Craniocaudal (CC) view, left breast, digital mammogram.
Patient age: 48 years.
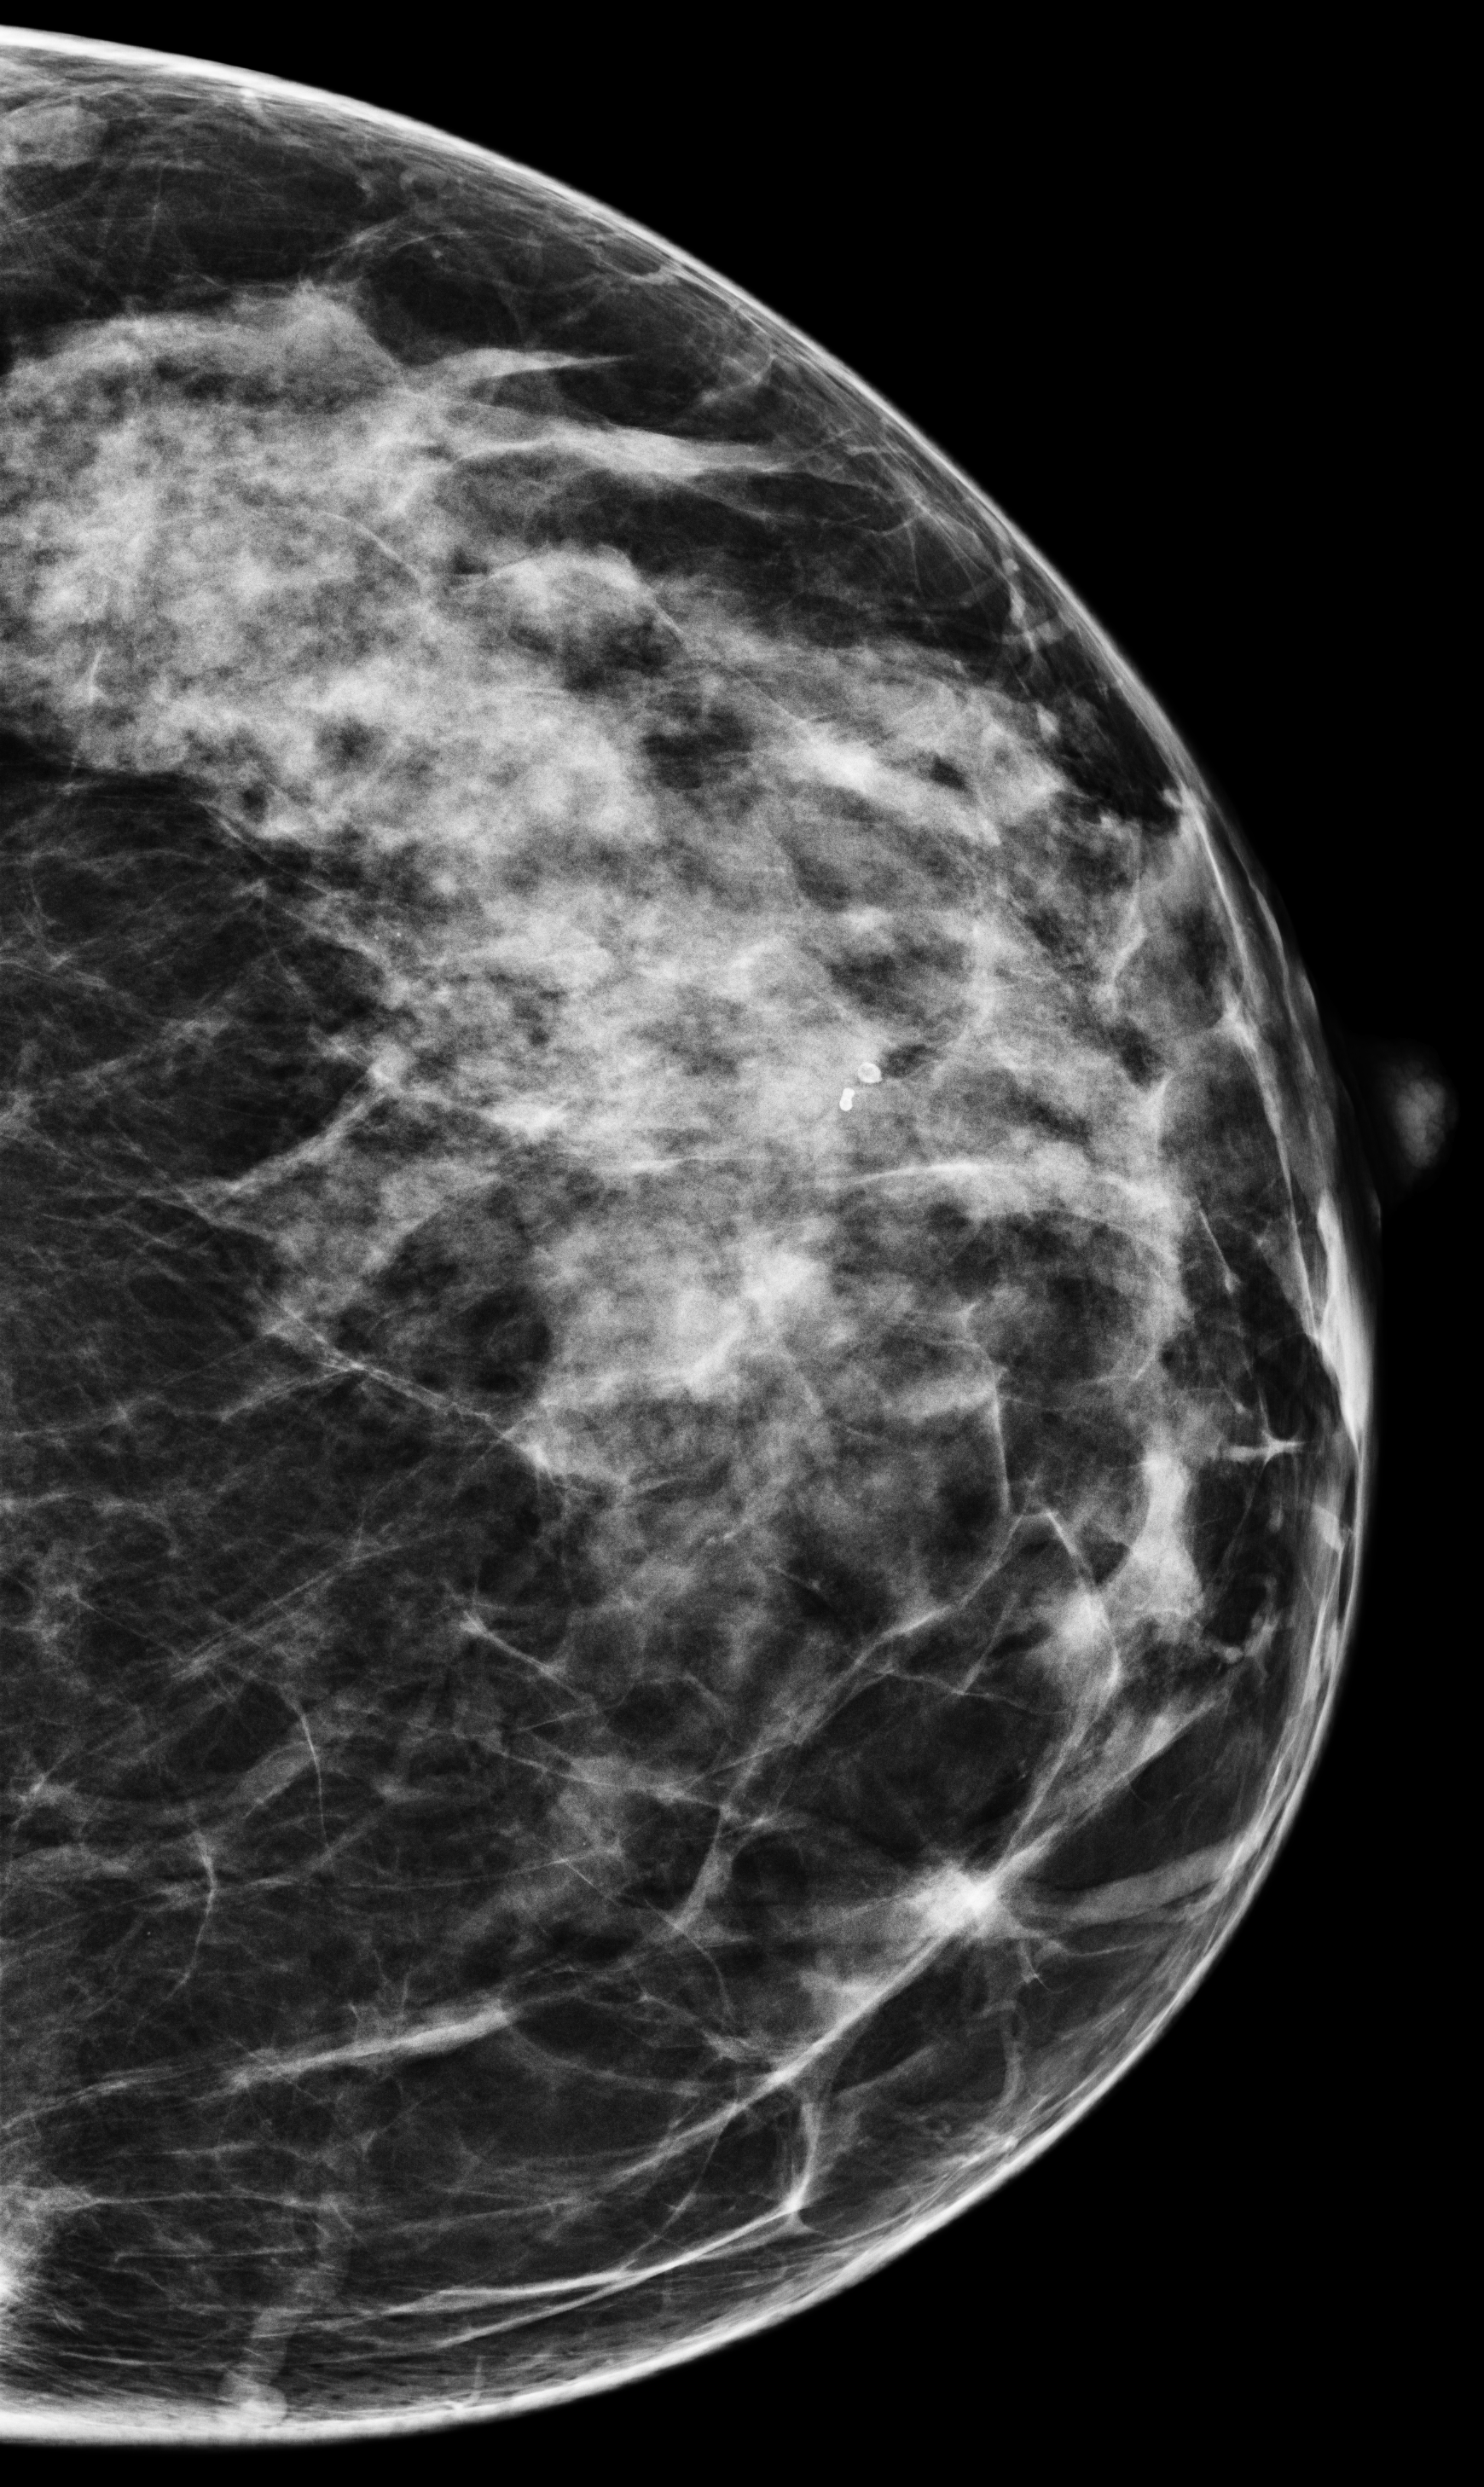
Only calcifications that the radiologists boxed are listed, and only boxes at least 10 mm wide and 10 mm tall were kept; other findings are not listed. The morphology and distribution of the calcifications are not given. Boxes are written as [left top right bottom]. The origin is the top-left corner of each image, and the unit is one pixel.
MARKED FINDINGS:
Calcifications are marked in image 1 (one box): [307 835 466 983].
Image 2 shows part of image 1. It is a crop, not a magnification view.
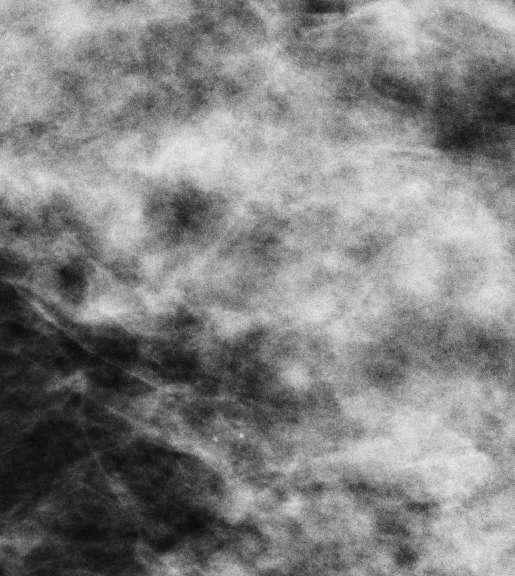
The marked calcifications lie within [134 319 320 493] in image 2.